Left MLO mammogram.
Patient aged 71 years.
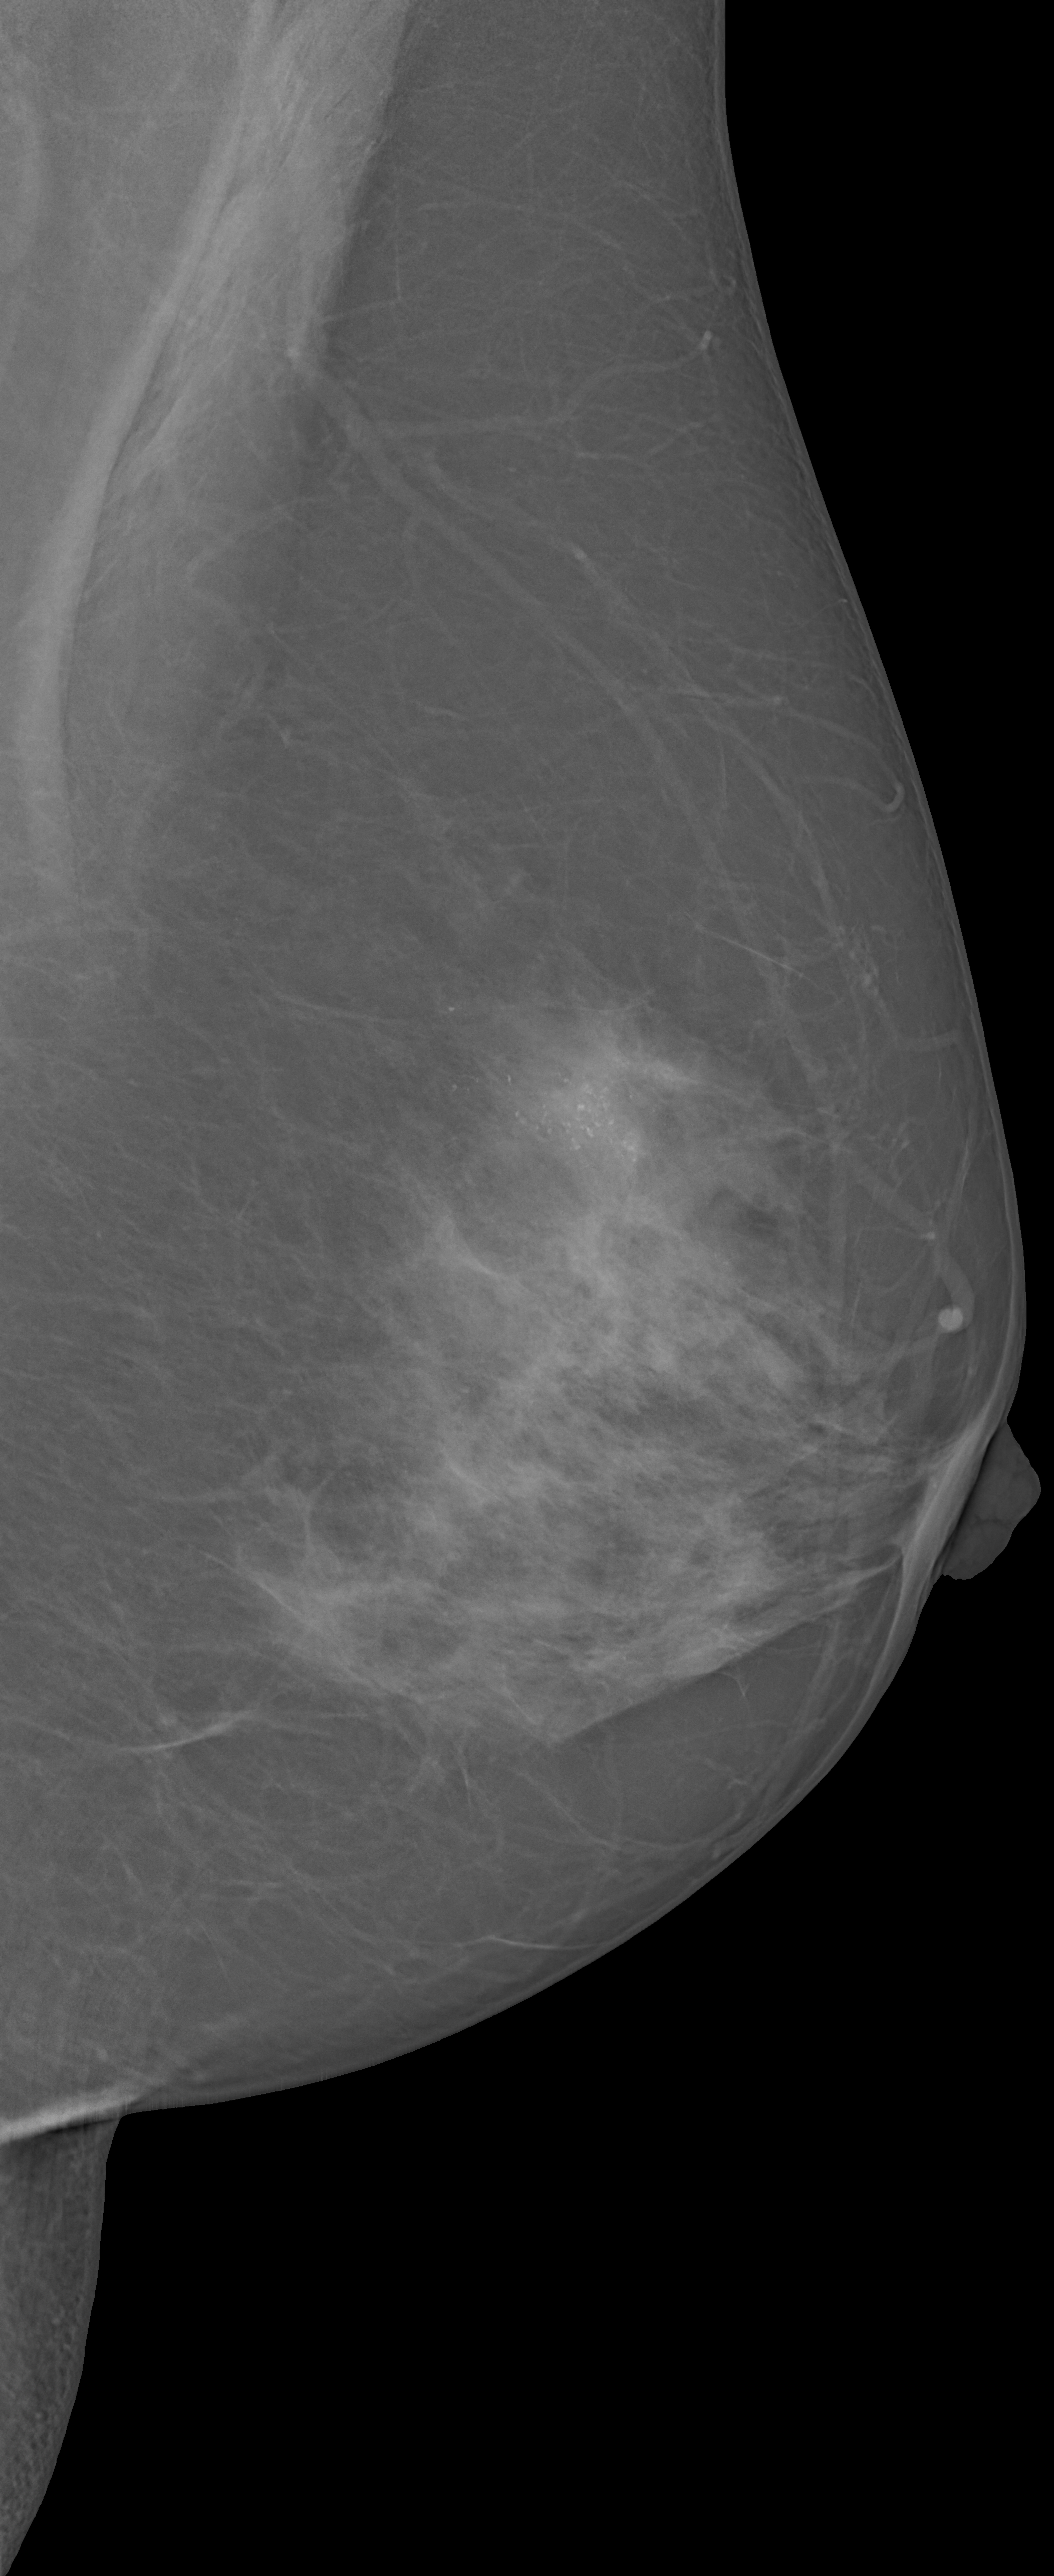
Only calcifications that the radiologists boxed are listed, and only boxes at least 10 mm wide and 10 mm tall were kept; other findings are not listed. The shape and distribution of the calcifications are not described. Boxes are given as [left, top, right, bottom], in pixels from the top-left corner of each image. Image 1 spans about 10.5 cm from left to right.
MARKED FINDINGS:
Marked in image 1: microcalcifications, at [505, 1046, 649, 1169].
The box measures about 14 x 12 mm (width x height).
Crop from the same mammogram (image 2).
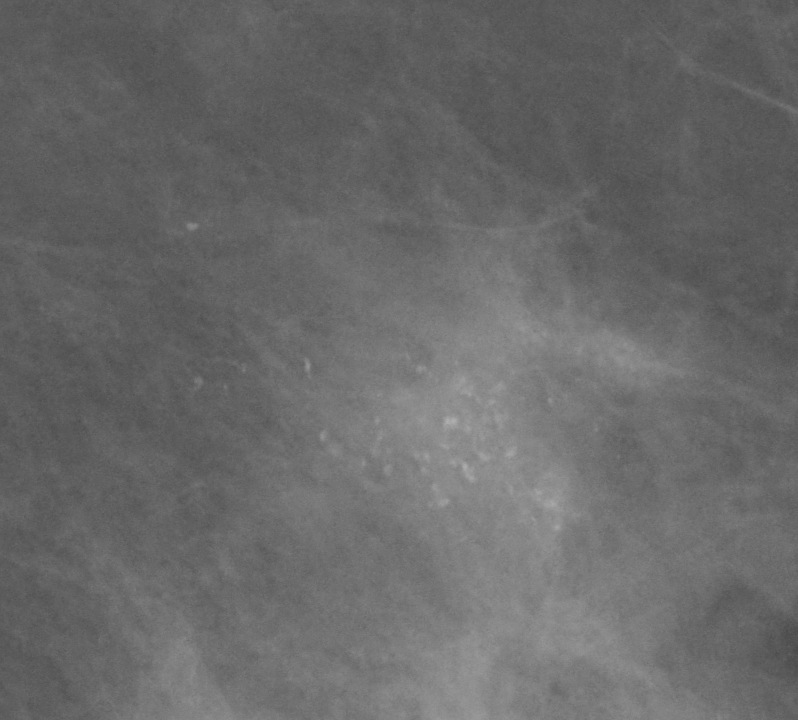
In image 2, one box marks microcalcifications, at [299, 301, 587, 546].